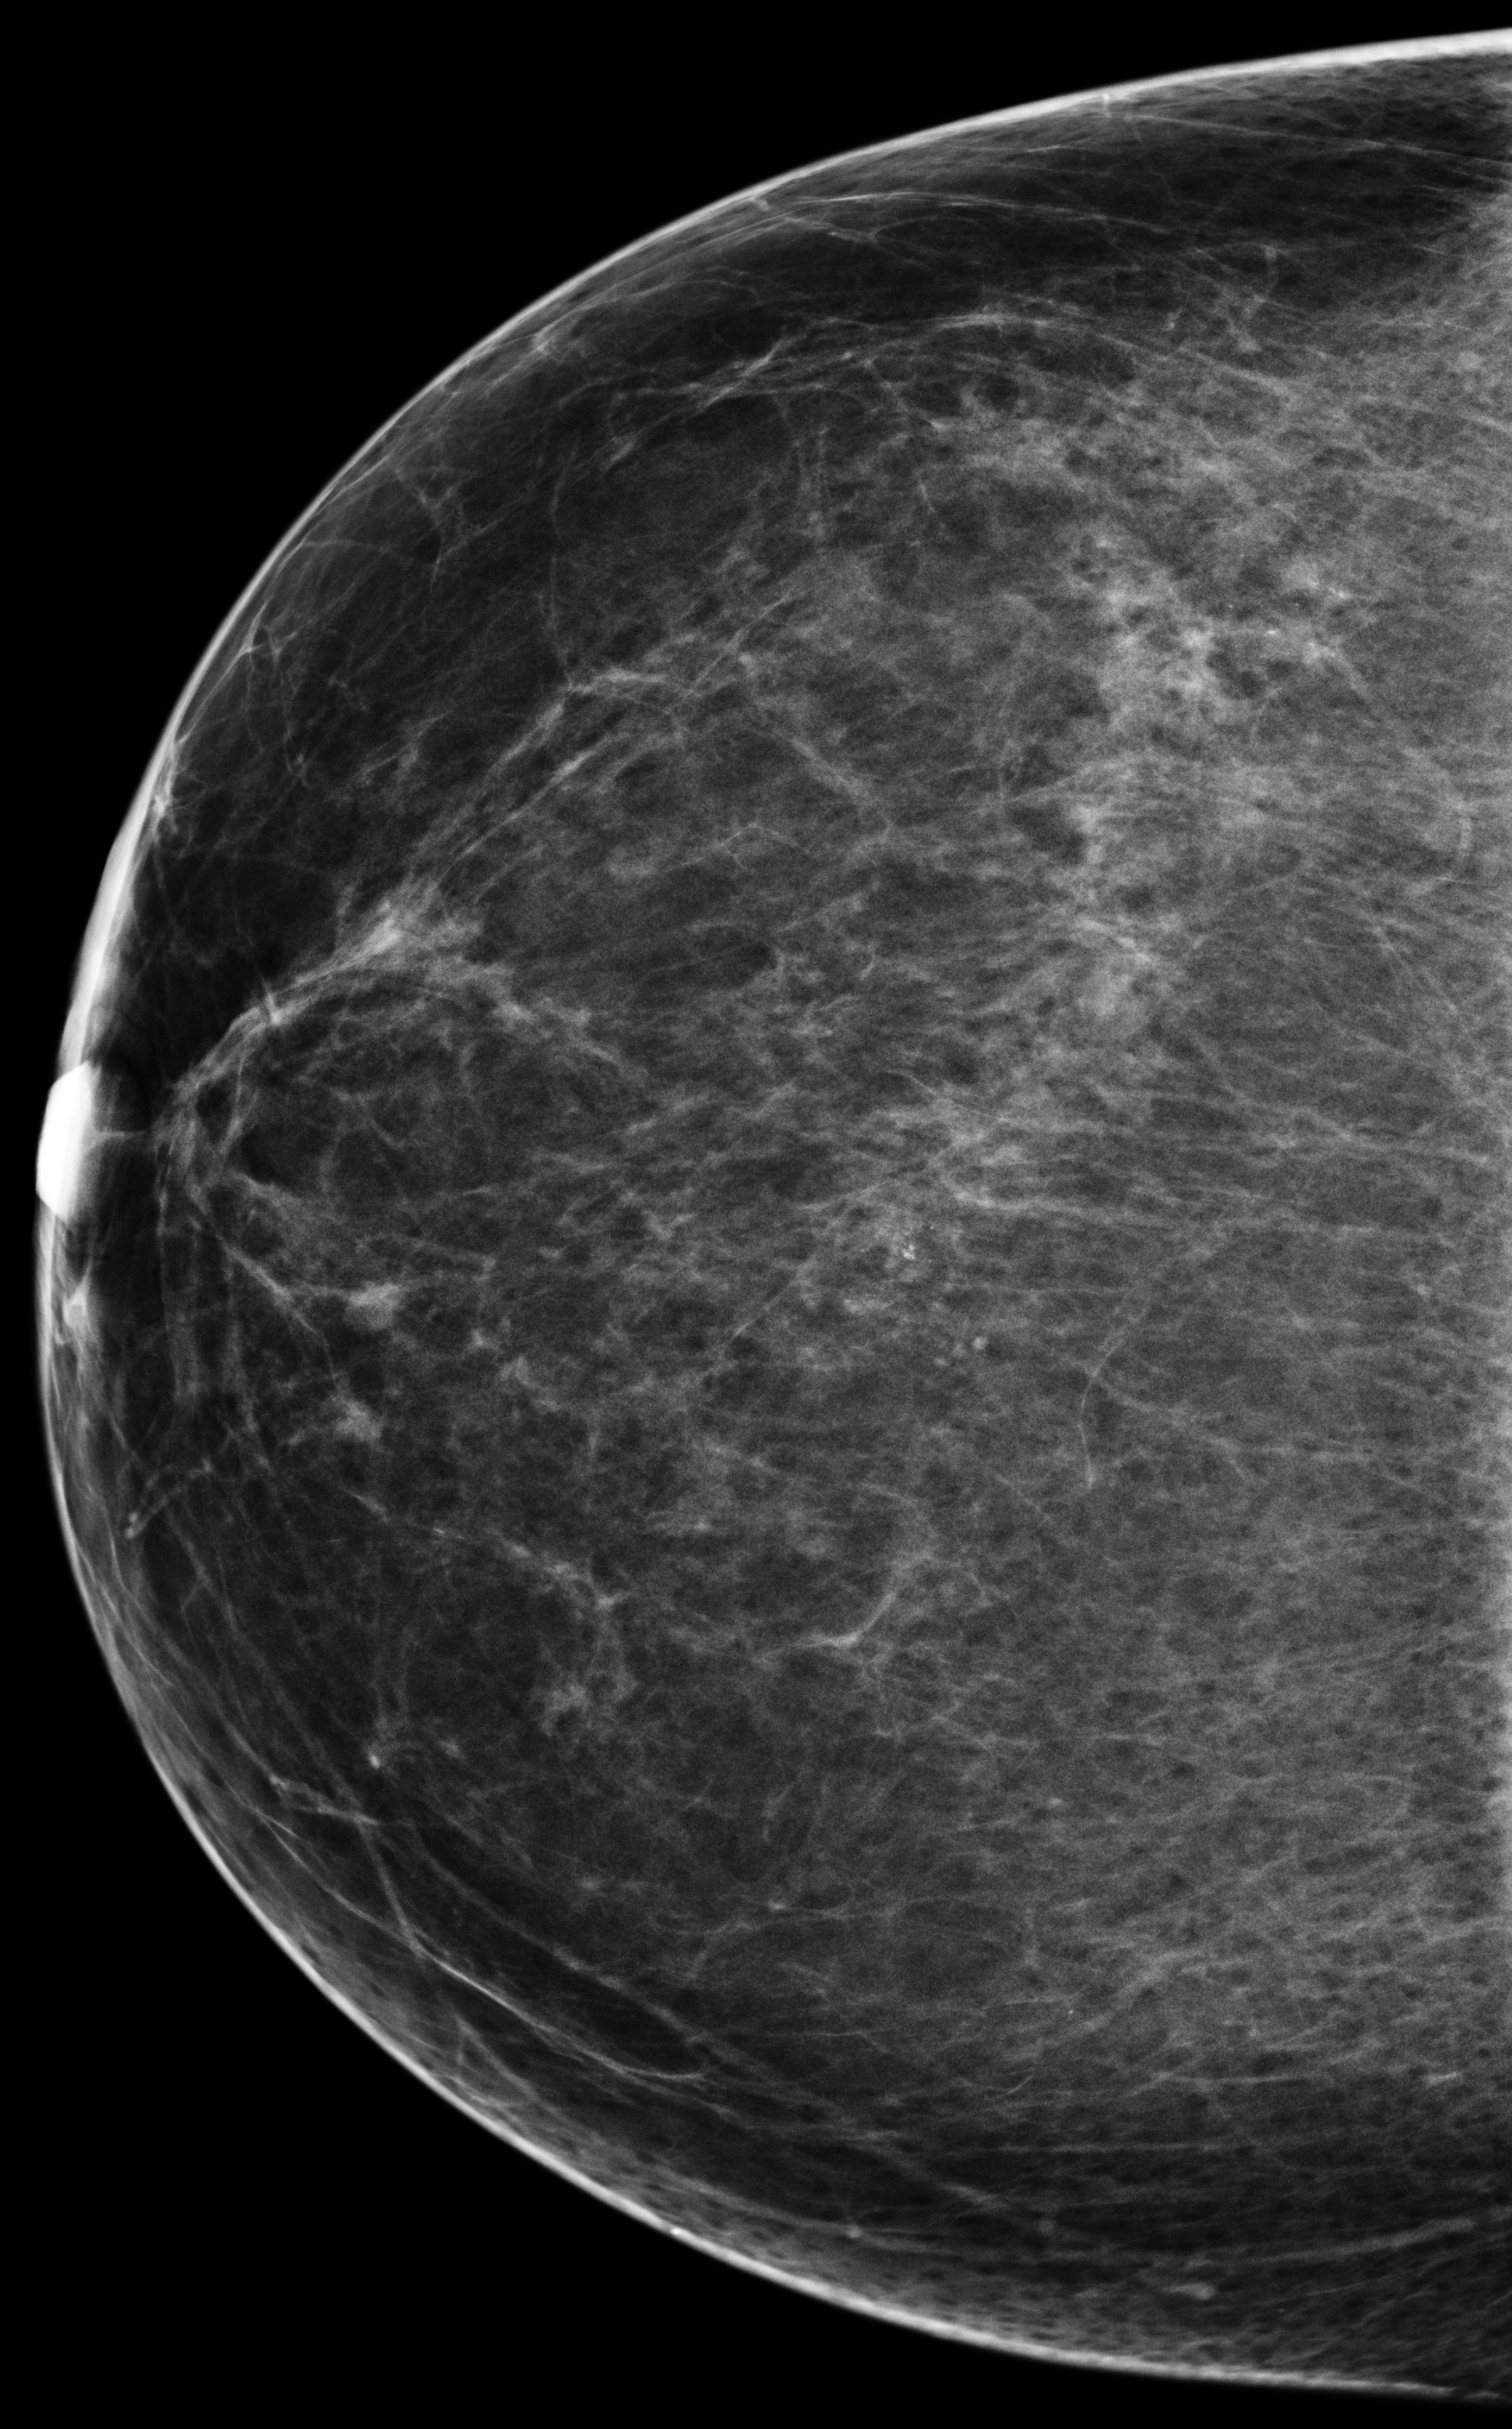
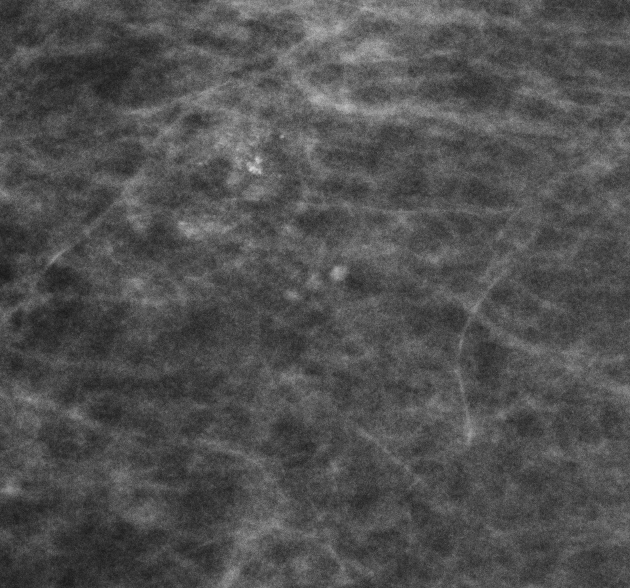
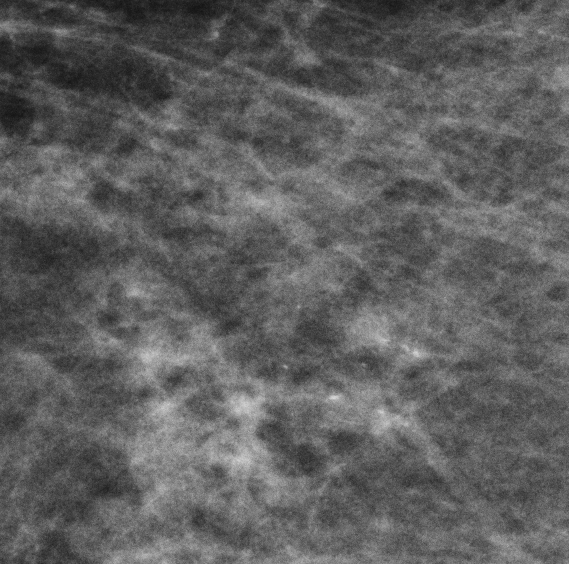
Right craniocaudal (CC) mammogram.
The image comes from a Hologic system.
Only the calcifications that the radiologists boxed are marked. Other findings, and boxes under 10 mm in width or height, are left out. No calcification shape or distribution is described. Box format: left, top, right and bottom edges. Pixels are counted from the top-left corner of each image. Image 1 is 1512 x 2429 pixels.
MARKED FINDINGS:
In image 1, two boxes mark calcifications, at {"left": 827, "top": 1192, "right": 974, "bottom": 1352} and {"left": 1237, "top": 508, "right": 1370, "bottom": 698}.
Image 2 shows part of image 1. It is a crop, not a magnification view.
Within this crop (image 2) the box around the marked calcifications lies at {"left": 158, "top": 94, "right": 332, "bottom": 284}.
Image 2 contains the first of the boxes listed for image 1.
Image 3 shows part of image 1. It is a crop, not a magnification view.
In image 3, the box around the marked calcifications lies at {"left": 293, "top": 251, "right": 450, "bottom": 475}.
Image 3 contains the second of the boxes listed for image 1.